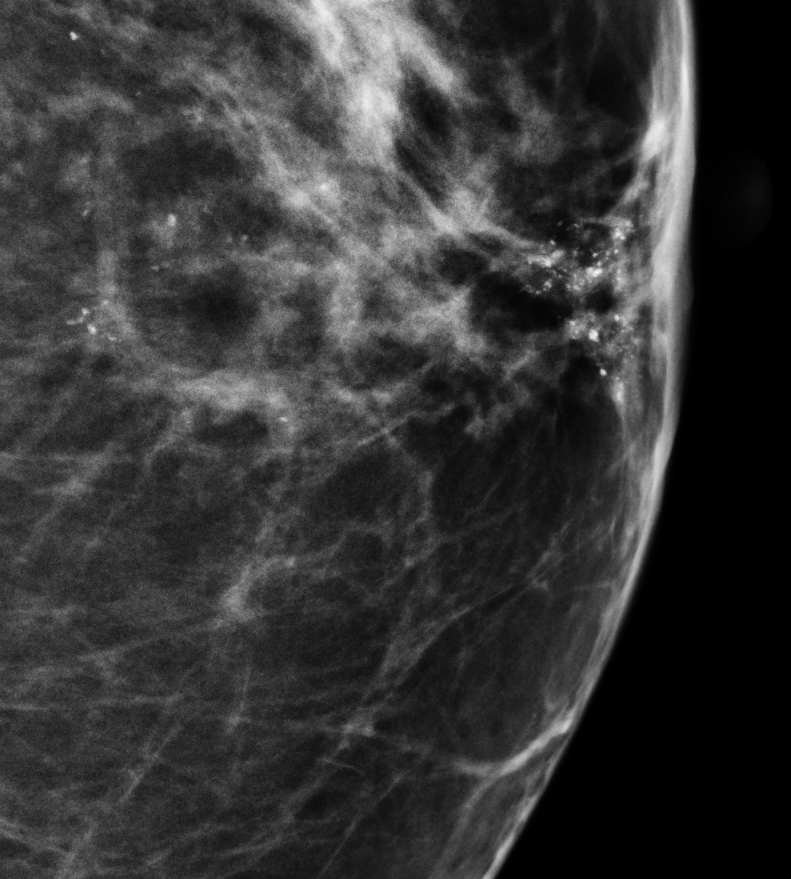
Part of a mammogram, cropped from the full view.
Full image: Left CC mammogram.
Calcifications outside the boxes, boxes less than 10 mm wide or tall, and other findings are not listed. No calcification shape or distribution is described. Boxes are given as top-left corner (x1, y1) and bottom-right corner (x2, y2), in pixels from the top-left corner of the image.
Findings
Calcifications are marked (two boxes): {"x1": 60, "y1": 131, "x2": 277, "y2": 384} and {"x1": 491, "y1": 116, "x2": 674, "y2": 447}.